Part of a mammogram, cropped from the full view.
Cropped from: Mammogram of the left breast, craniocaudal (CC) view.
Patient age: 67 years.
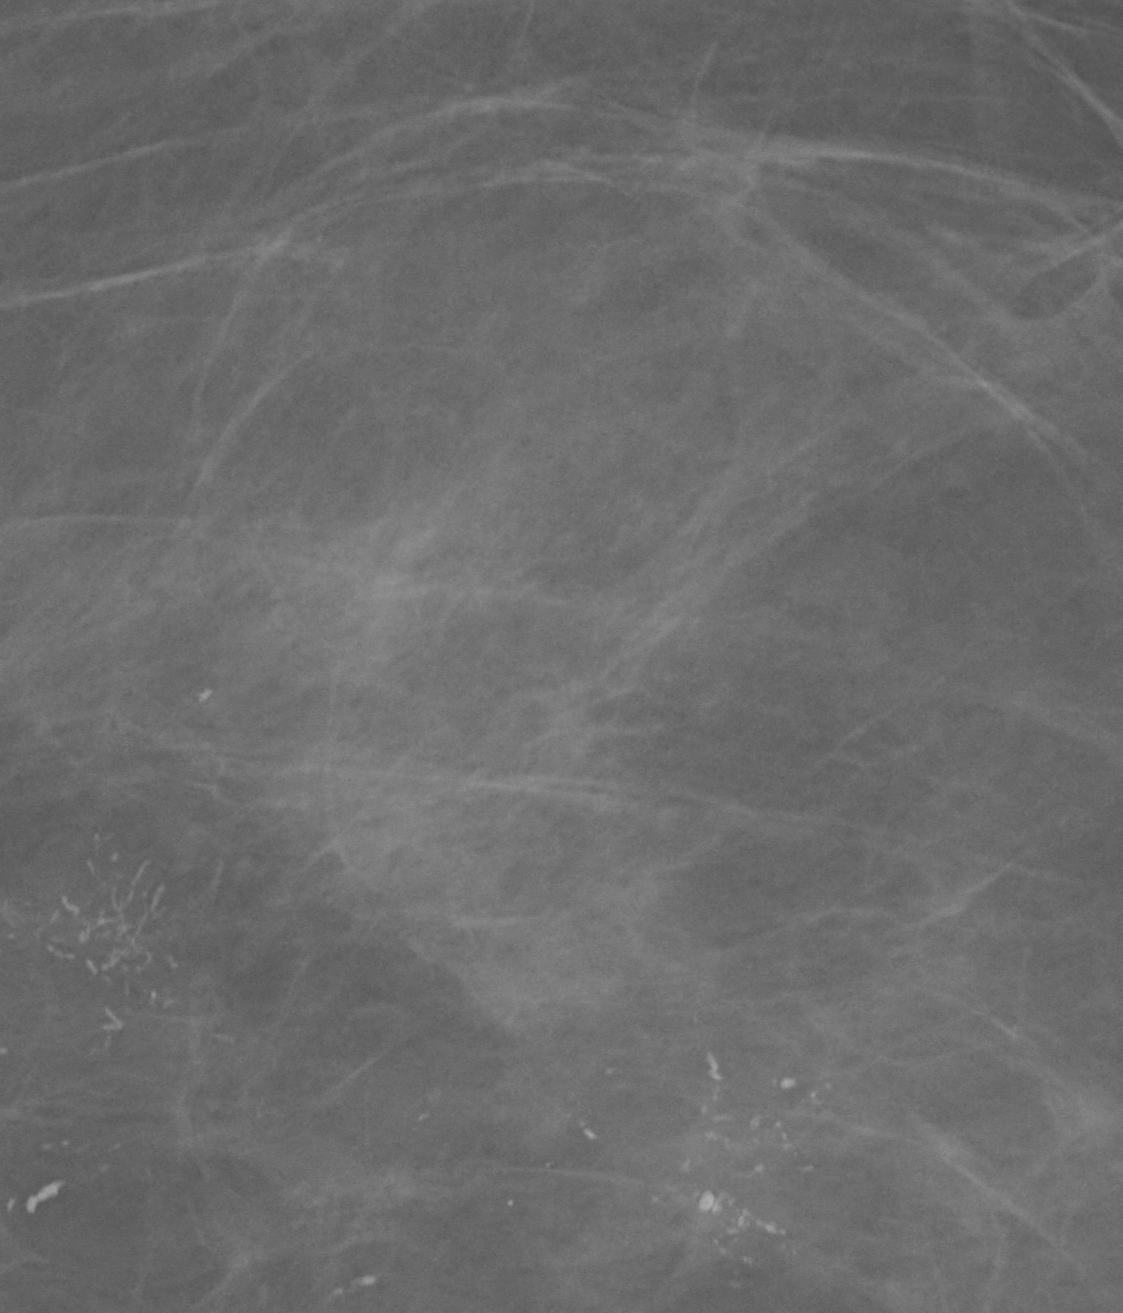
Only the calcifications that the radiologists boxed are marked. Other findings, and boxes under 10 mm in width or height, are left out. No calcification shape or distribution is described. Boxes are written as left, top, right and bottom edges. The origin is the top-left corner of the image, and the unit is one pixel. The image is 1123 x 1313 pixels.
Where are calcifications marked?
The radiologists marked microcalcifications: {"left": 30, "top": 763, "right": 285, "bottom": 1213} and {"left": 613, "top": 1057, "right": 874, "bottom": 1310}.